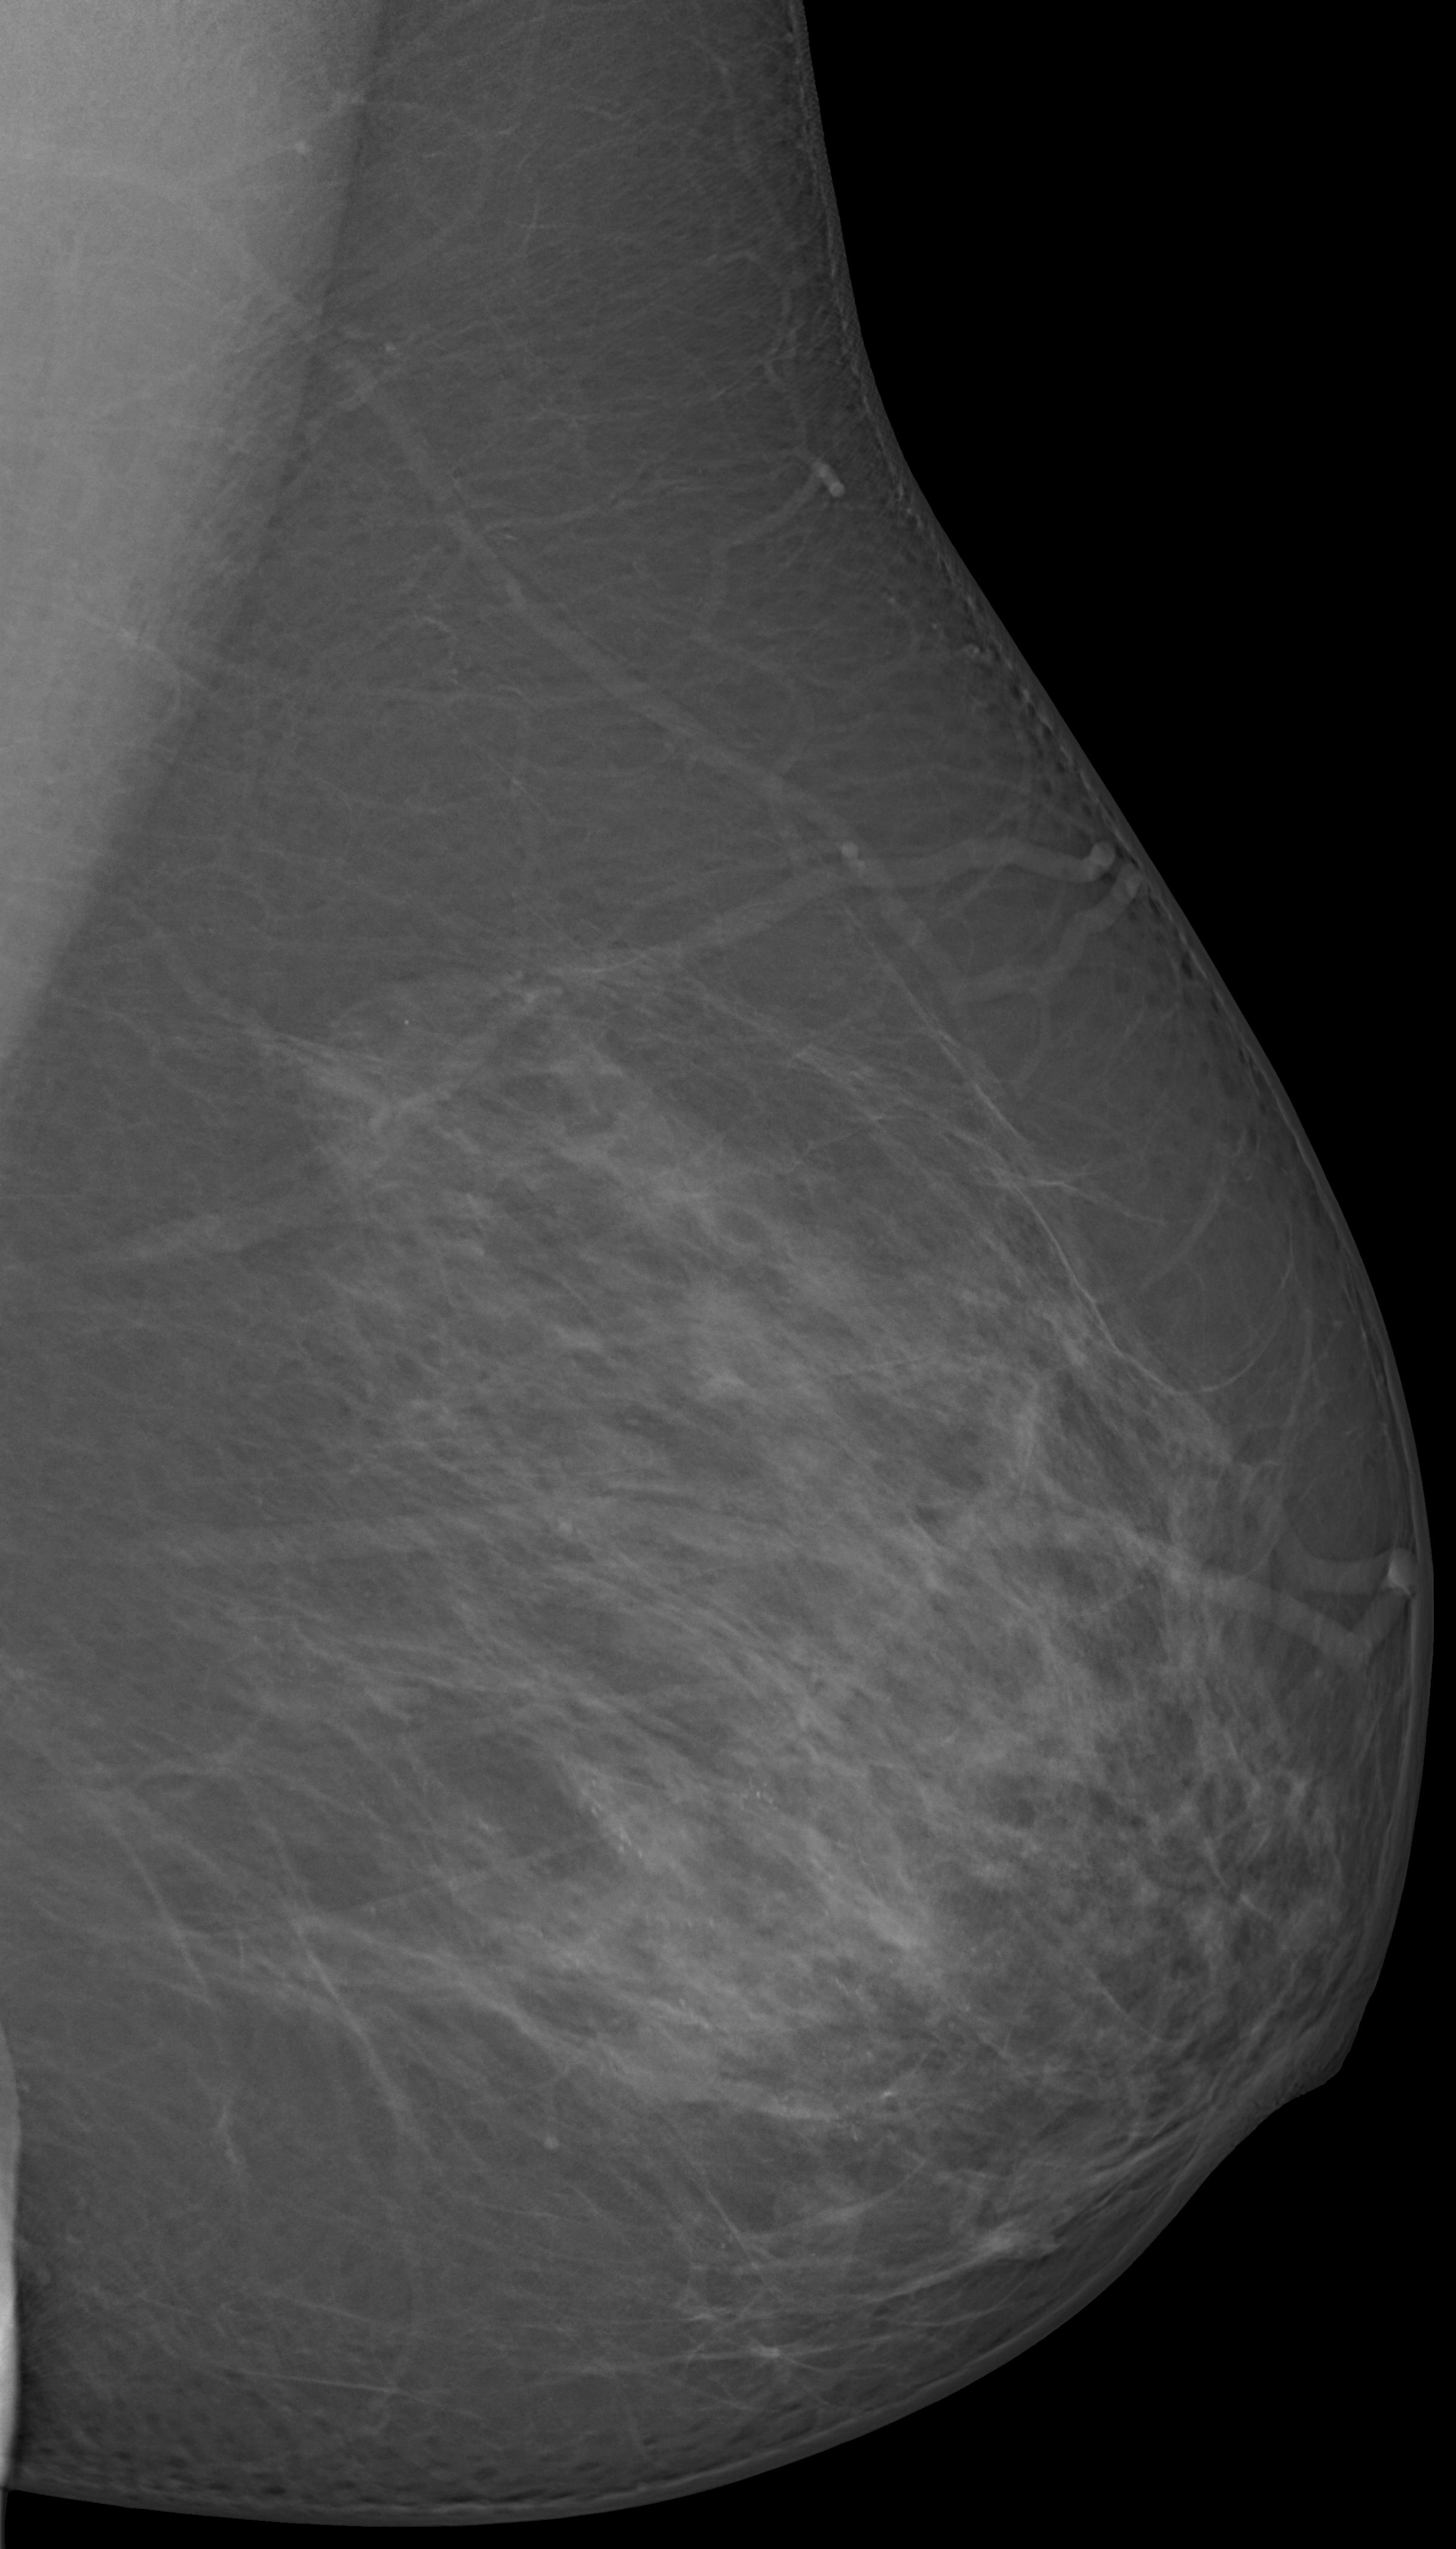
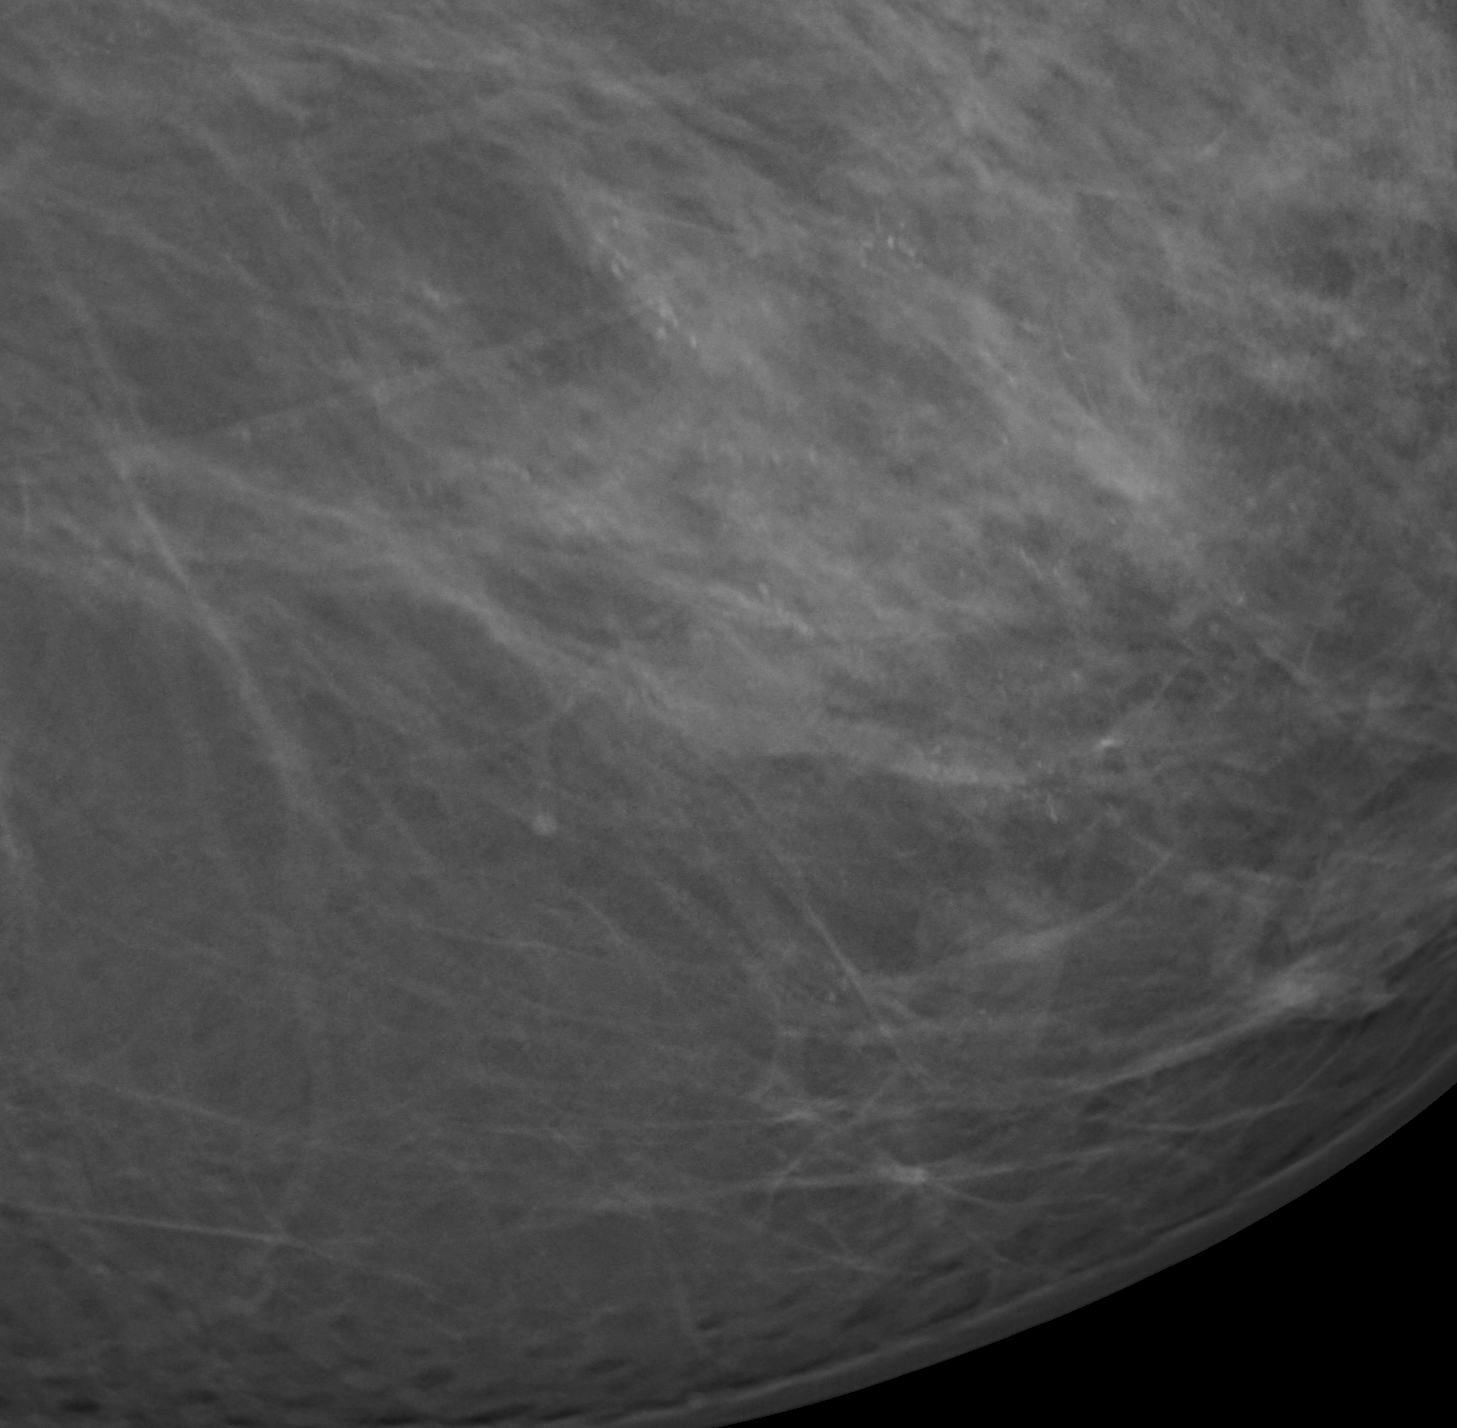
Mammogram of the left breast, mediolateral oblique view.
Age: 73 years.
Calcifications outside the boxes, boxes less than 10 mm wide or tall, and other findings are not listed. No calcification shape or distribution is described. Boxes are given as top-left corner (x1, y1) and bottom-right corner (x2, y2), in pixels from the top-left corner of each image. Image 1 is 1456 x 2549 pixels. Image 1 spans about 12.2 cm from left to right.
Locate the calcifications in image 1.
Marked in image 1: calcifications, at (x1=445, y1=1743, x2=1020, y2=2263).
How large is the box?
Size of the box: about 48 x 43 mm (width x height).
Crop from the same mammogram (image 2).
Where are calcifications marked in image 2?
Within this crop (image 2) the box around the marked calcifications lies at (x1=366, y1=156, x2=1328, y2=1025).